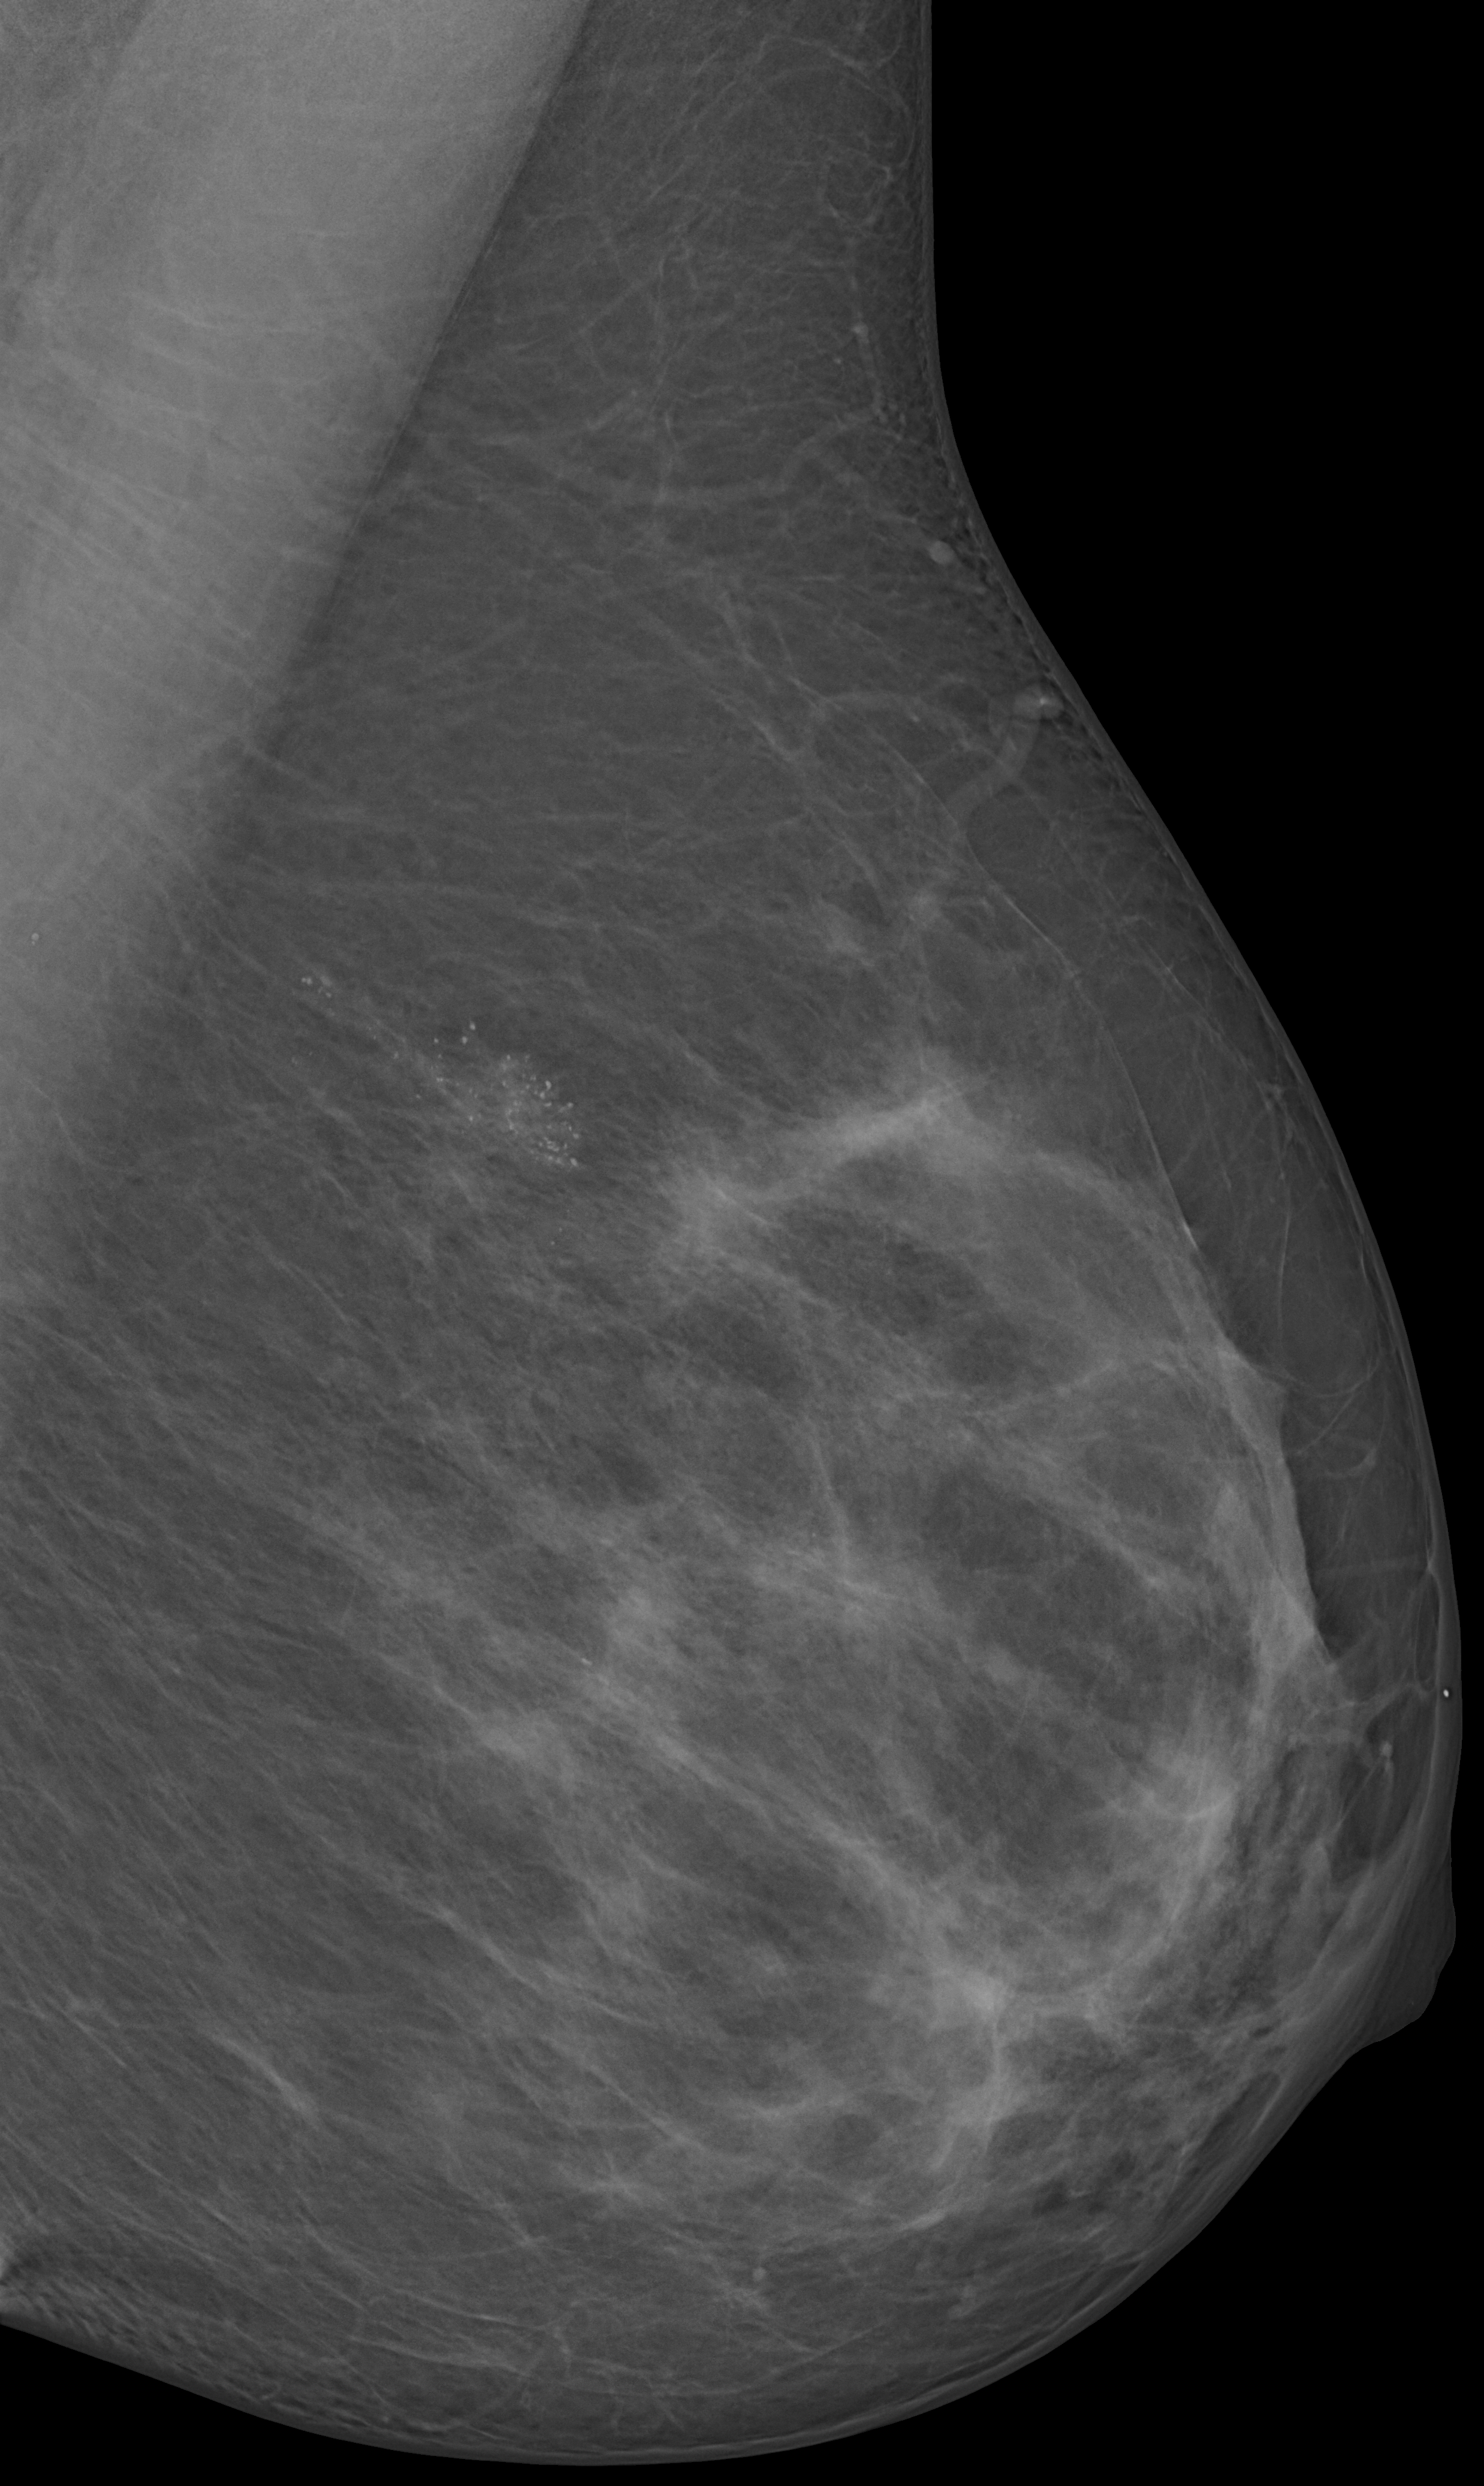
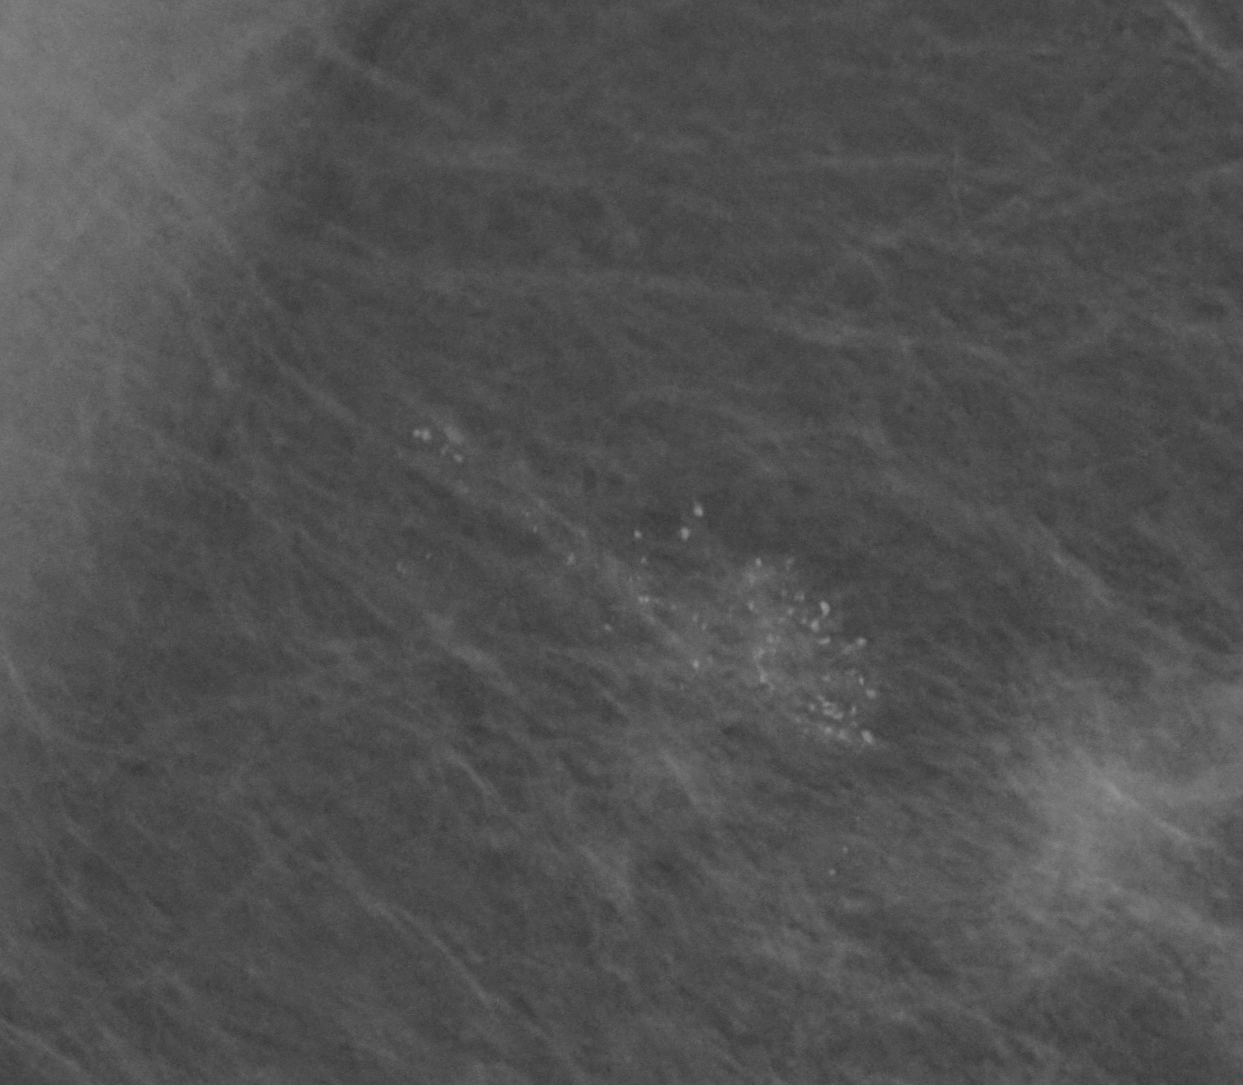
Examination: mammography. Left breast, mediolateral oblique view.
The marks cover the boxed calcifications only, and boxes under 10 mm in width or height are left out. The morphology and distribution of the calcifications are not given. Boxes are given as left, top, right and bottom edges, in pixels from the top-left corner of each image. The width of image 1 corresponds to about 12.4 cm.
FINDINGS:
In image 1, one box marks calcifications, at (left=278, top=961, right=598, bottom=1176).
Size of the box: about 27 x 18 mm (width x height).
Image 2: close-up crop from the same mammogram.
The radiologists marked calcifications in image 2: (left=373, top=401, right=908, bottom=761).